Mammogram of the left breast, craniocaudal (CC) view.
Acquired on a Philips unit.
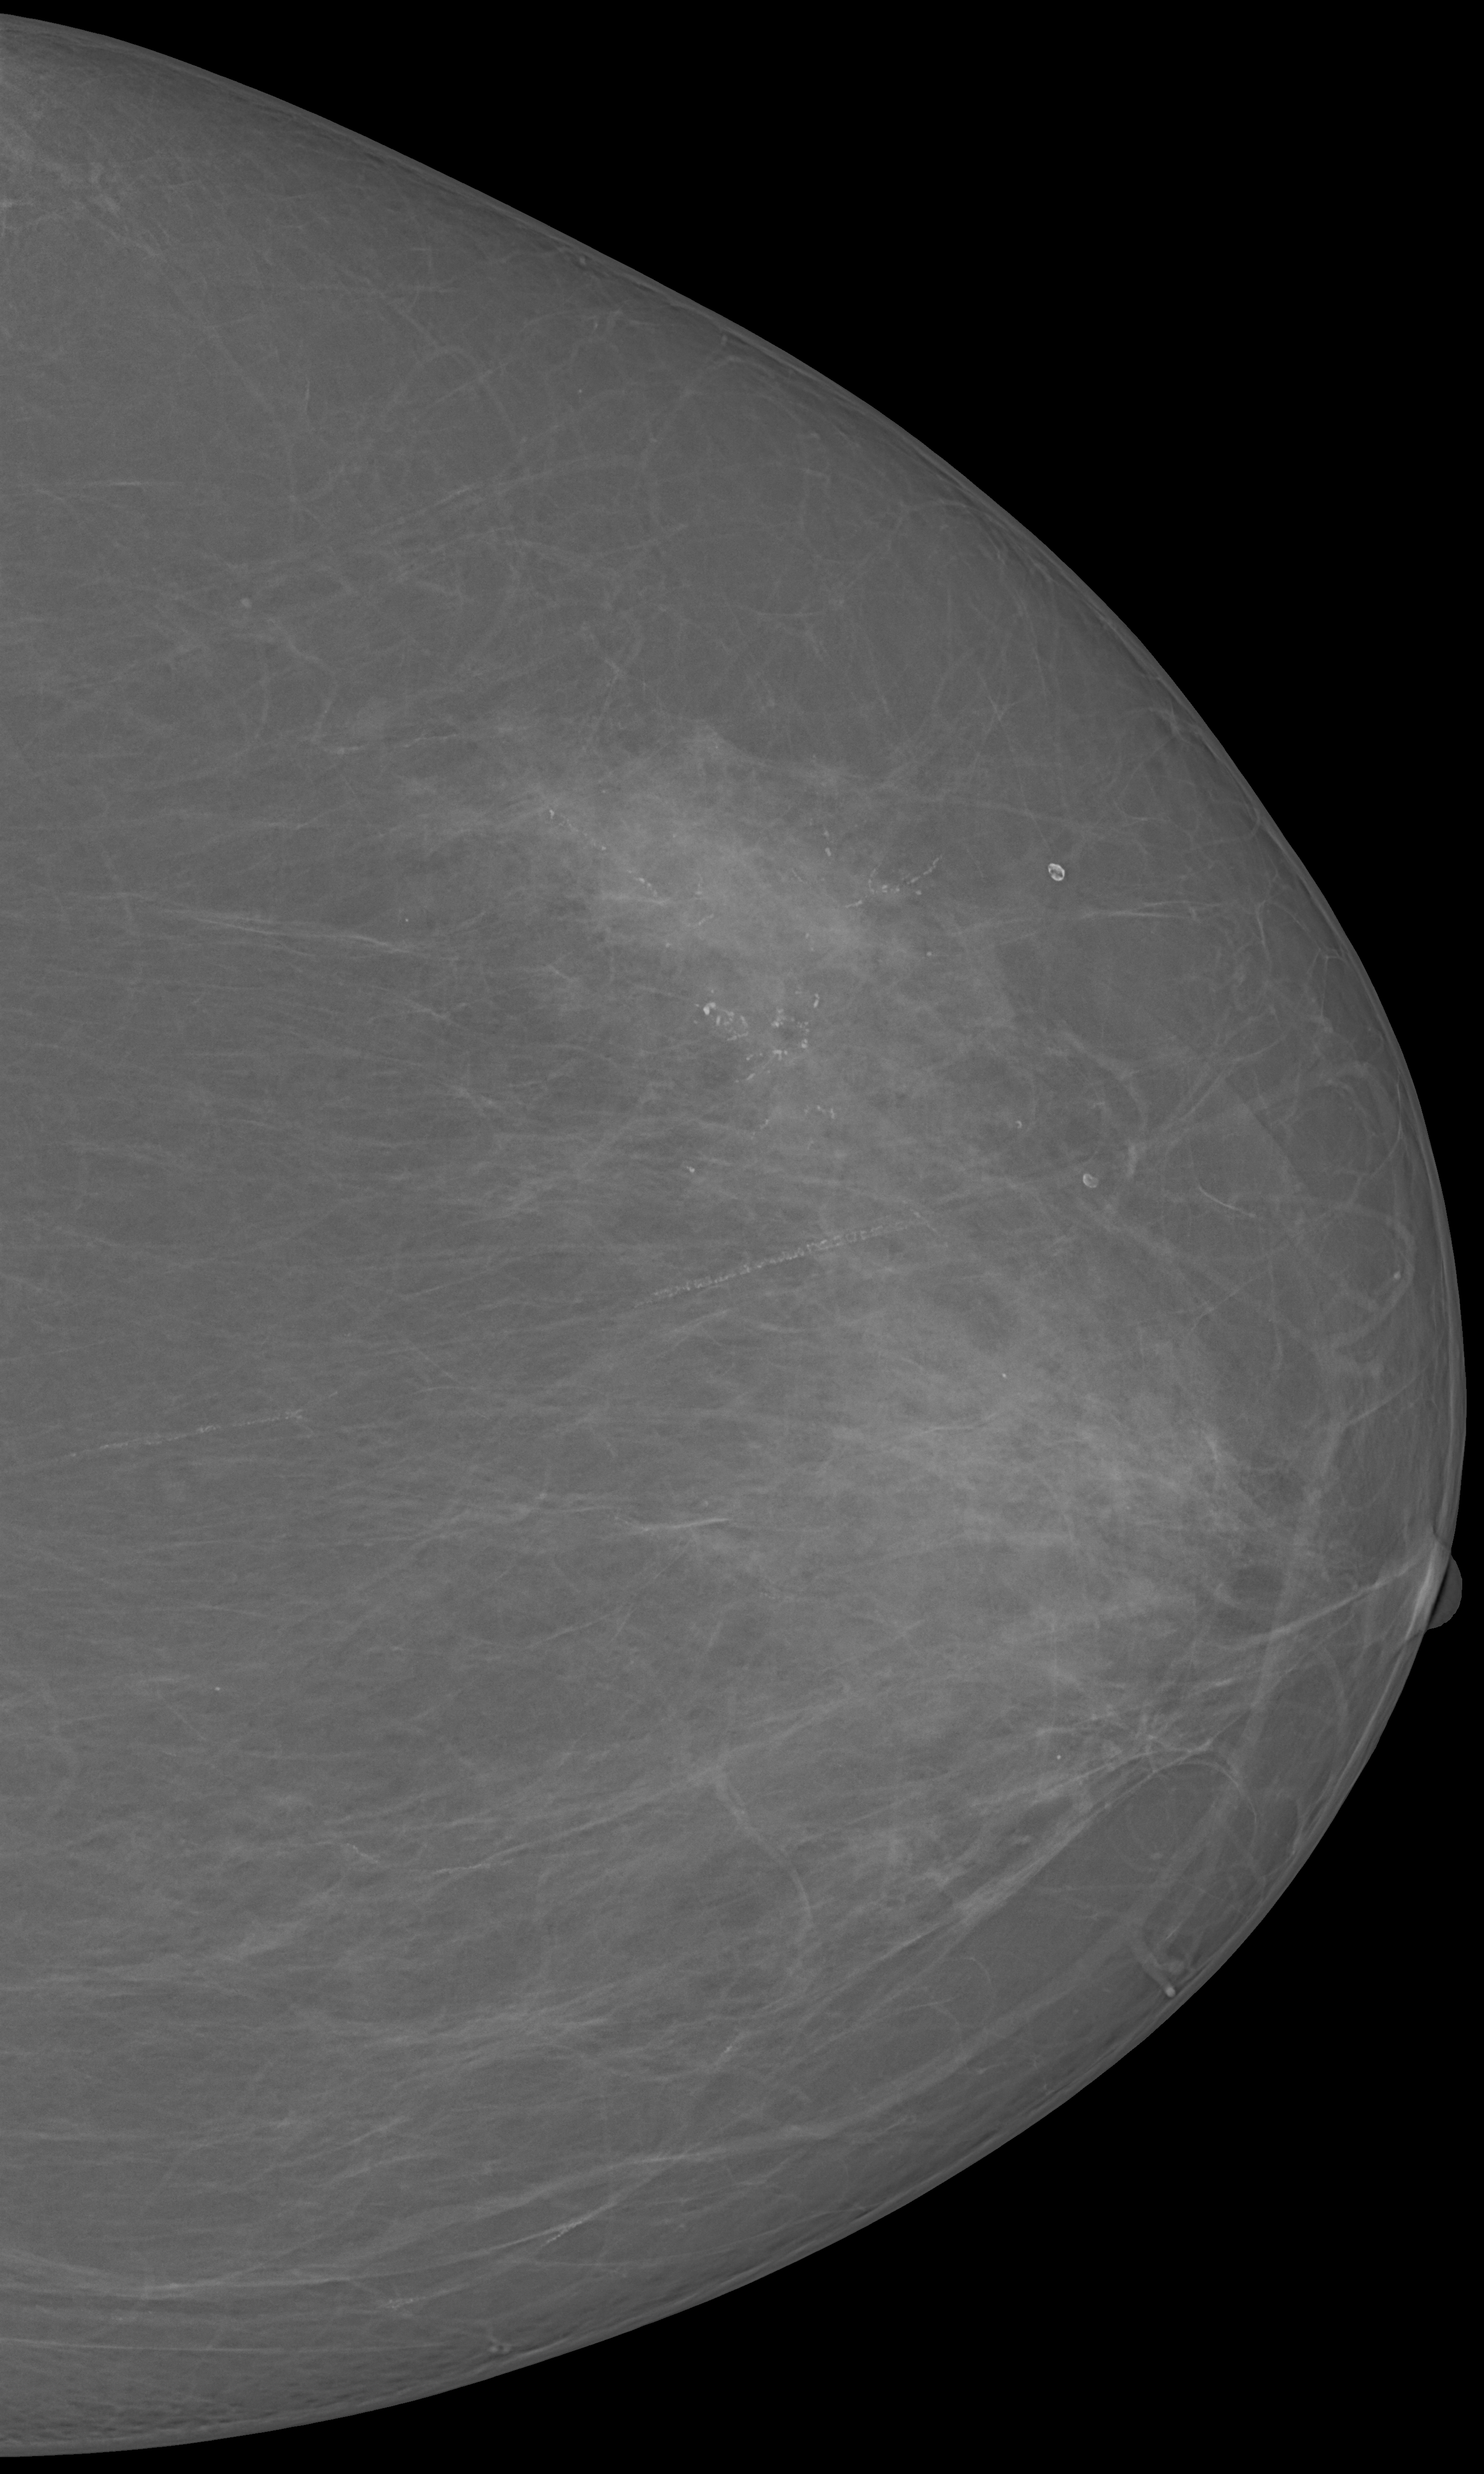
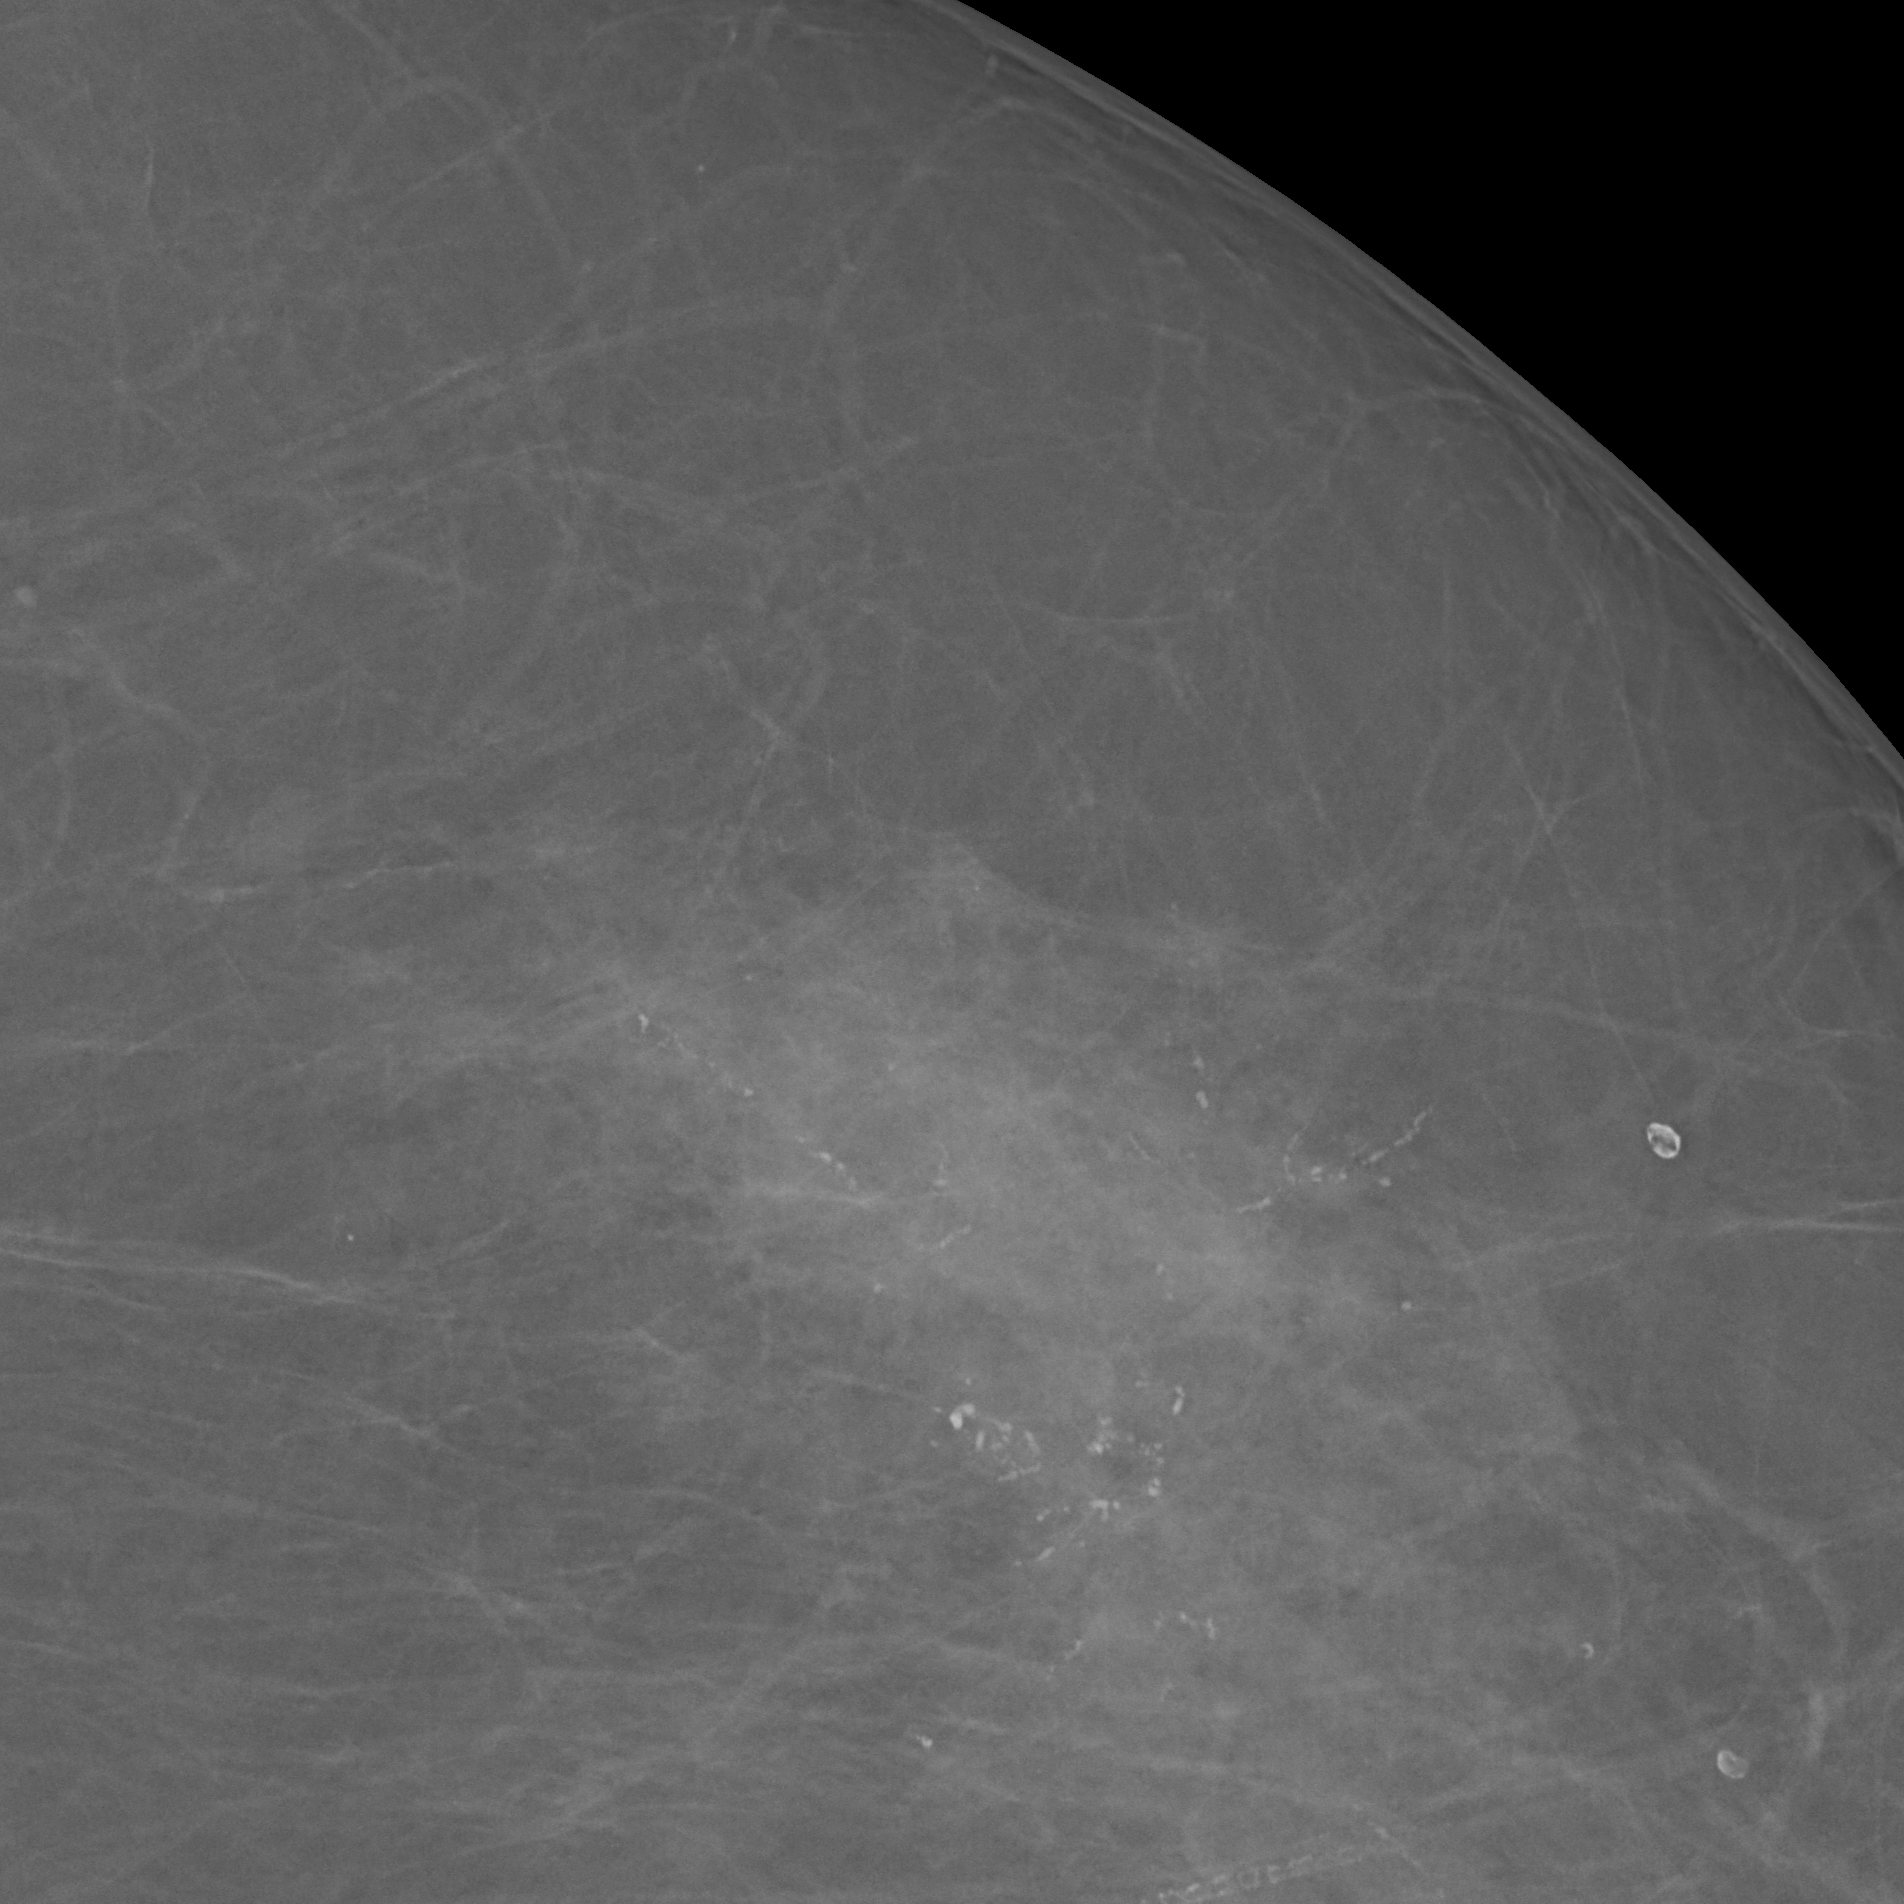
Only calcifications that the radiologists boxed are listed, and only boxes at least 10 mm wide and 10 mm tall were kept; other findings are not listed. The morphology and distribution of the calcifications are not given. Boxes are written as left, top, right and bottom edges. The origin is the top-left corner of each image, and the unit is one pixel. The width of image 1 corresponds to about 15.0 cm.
In image 1, one box marks microcalcifications, at {"left": 510, "top": 774, "right": 973, "bottom": 1183}.
The box measures about 47 x 41 mm (width x height).
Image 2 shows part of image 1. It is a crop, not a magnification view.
In image 2, one box marks microcalcifications, at {"left": 560, "top": 943, "right": 1494, "bottom": 1769}.